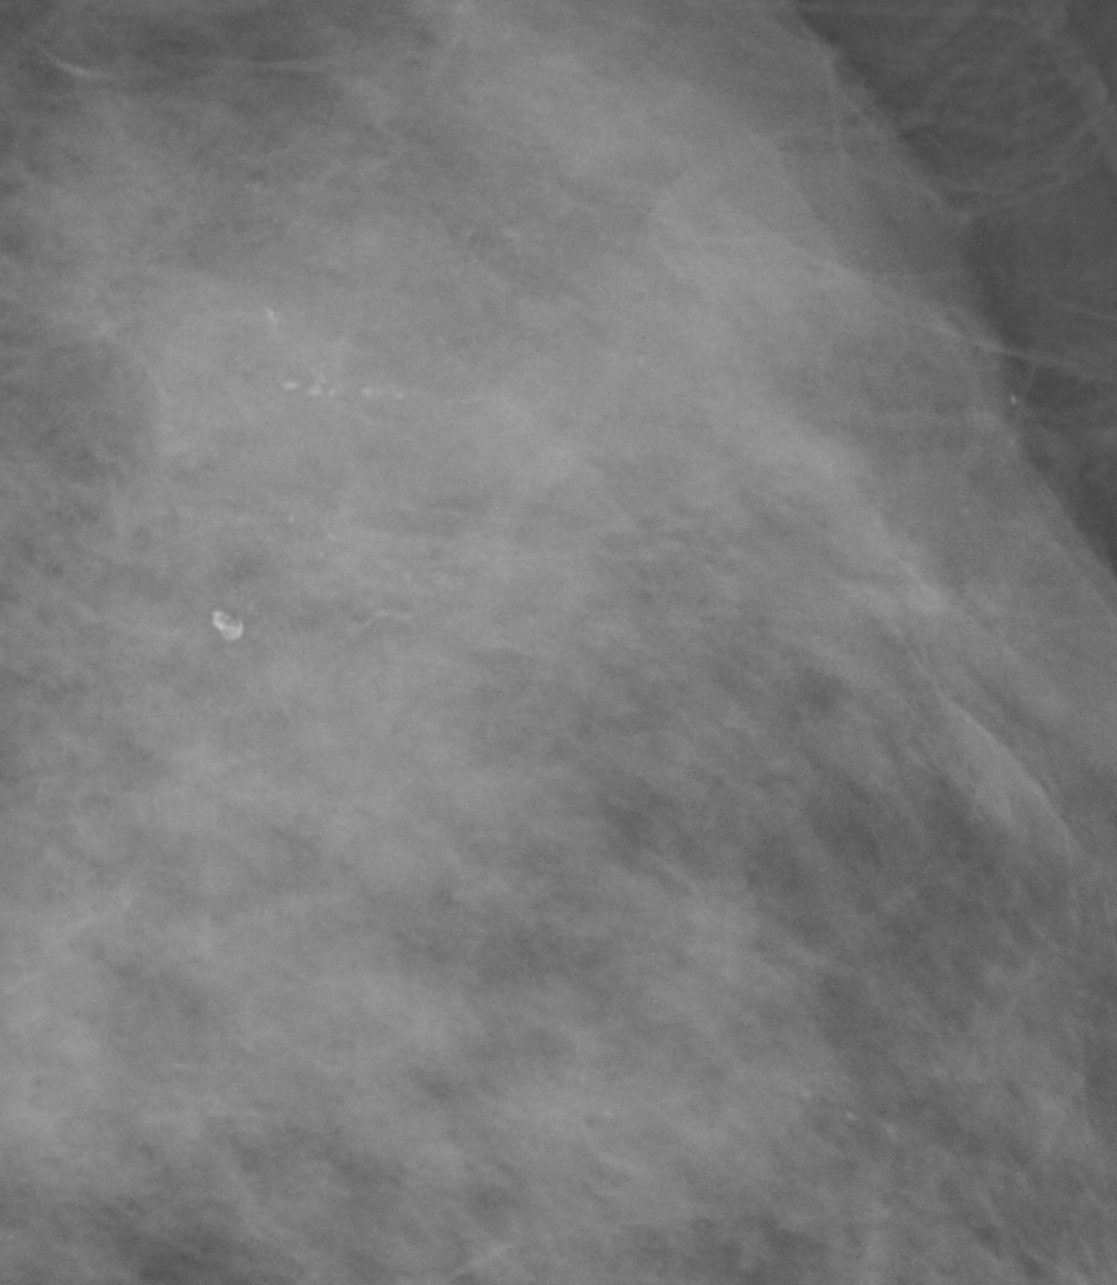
Part of a mammogram, cropped from the full view.
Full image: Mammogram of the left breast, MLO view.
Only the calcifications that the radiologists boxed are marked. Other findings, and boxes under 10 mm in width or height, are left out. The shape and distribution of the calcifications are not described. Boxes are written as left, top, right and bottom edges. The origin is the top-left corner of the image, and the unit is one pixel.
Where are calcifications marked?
Calcifications are marked (one box): (left=214, top=295, right=473, bottom=545).